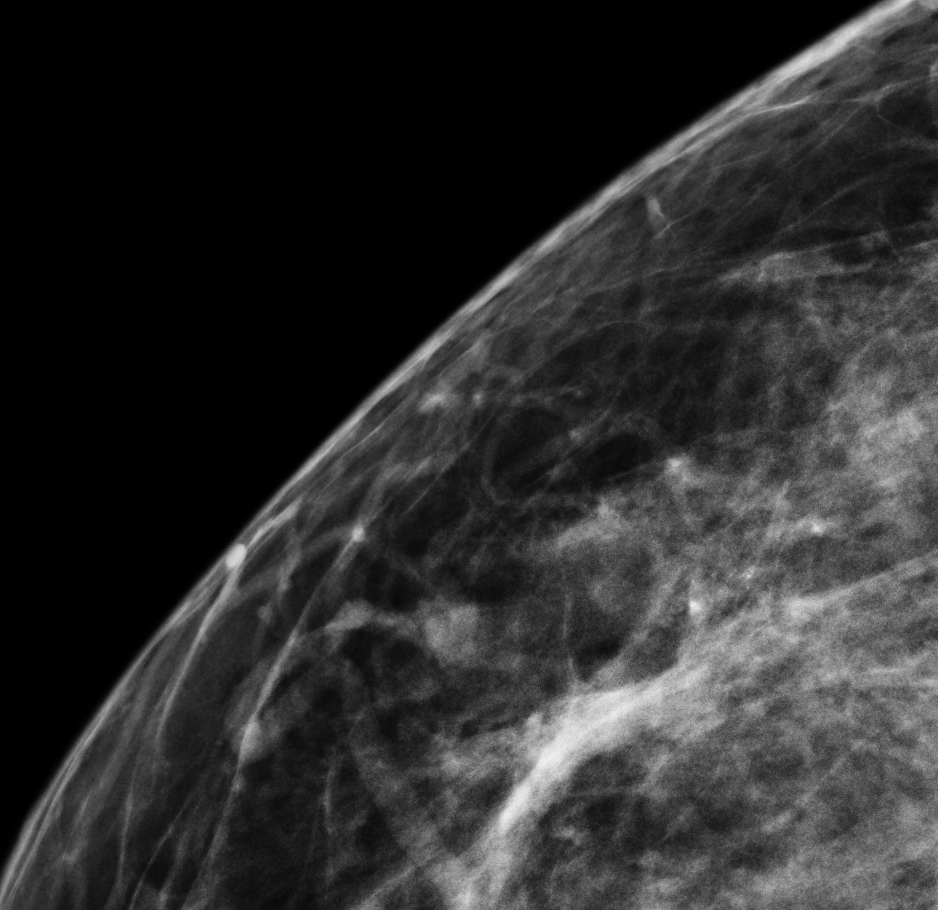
This image is cropped from a mammogram.
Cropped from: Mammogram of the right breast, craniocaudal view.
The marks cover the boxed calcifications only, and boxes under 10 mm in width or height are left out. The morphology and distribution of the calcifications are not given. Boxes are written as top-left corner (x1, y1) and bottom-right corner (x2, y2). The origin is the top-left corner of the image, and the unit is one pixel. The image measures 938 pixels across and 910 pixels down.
Calcifications are marked (one box): (x1=599, y1=475, x2=842, y2=717).